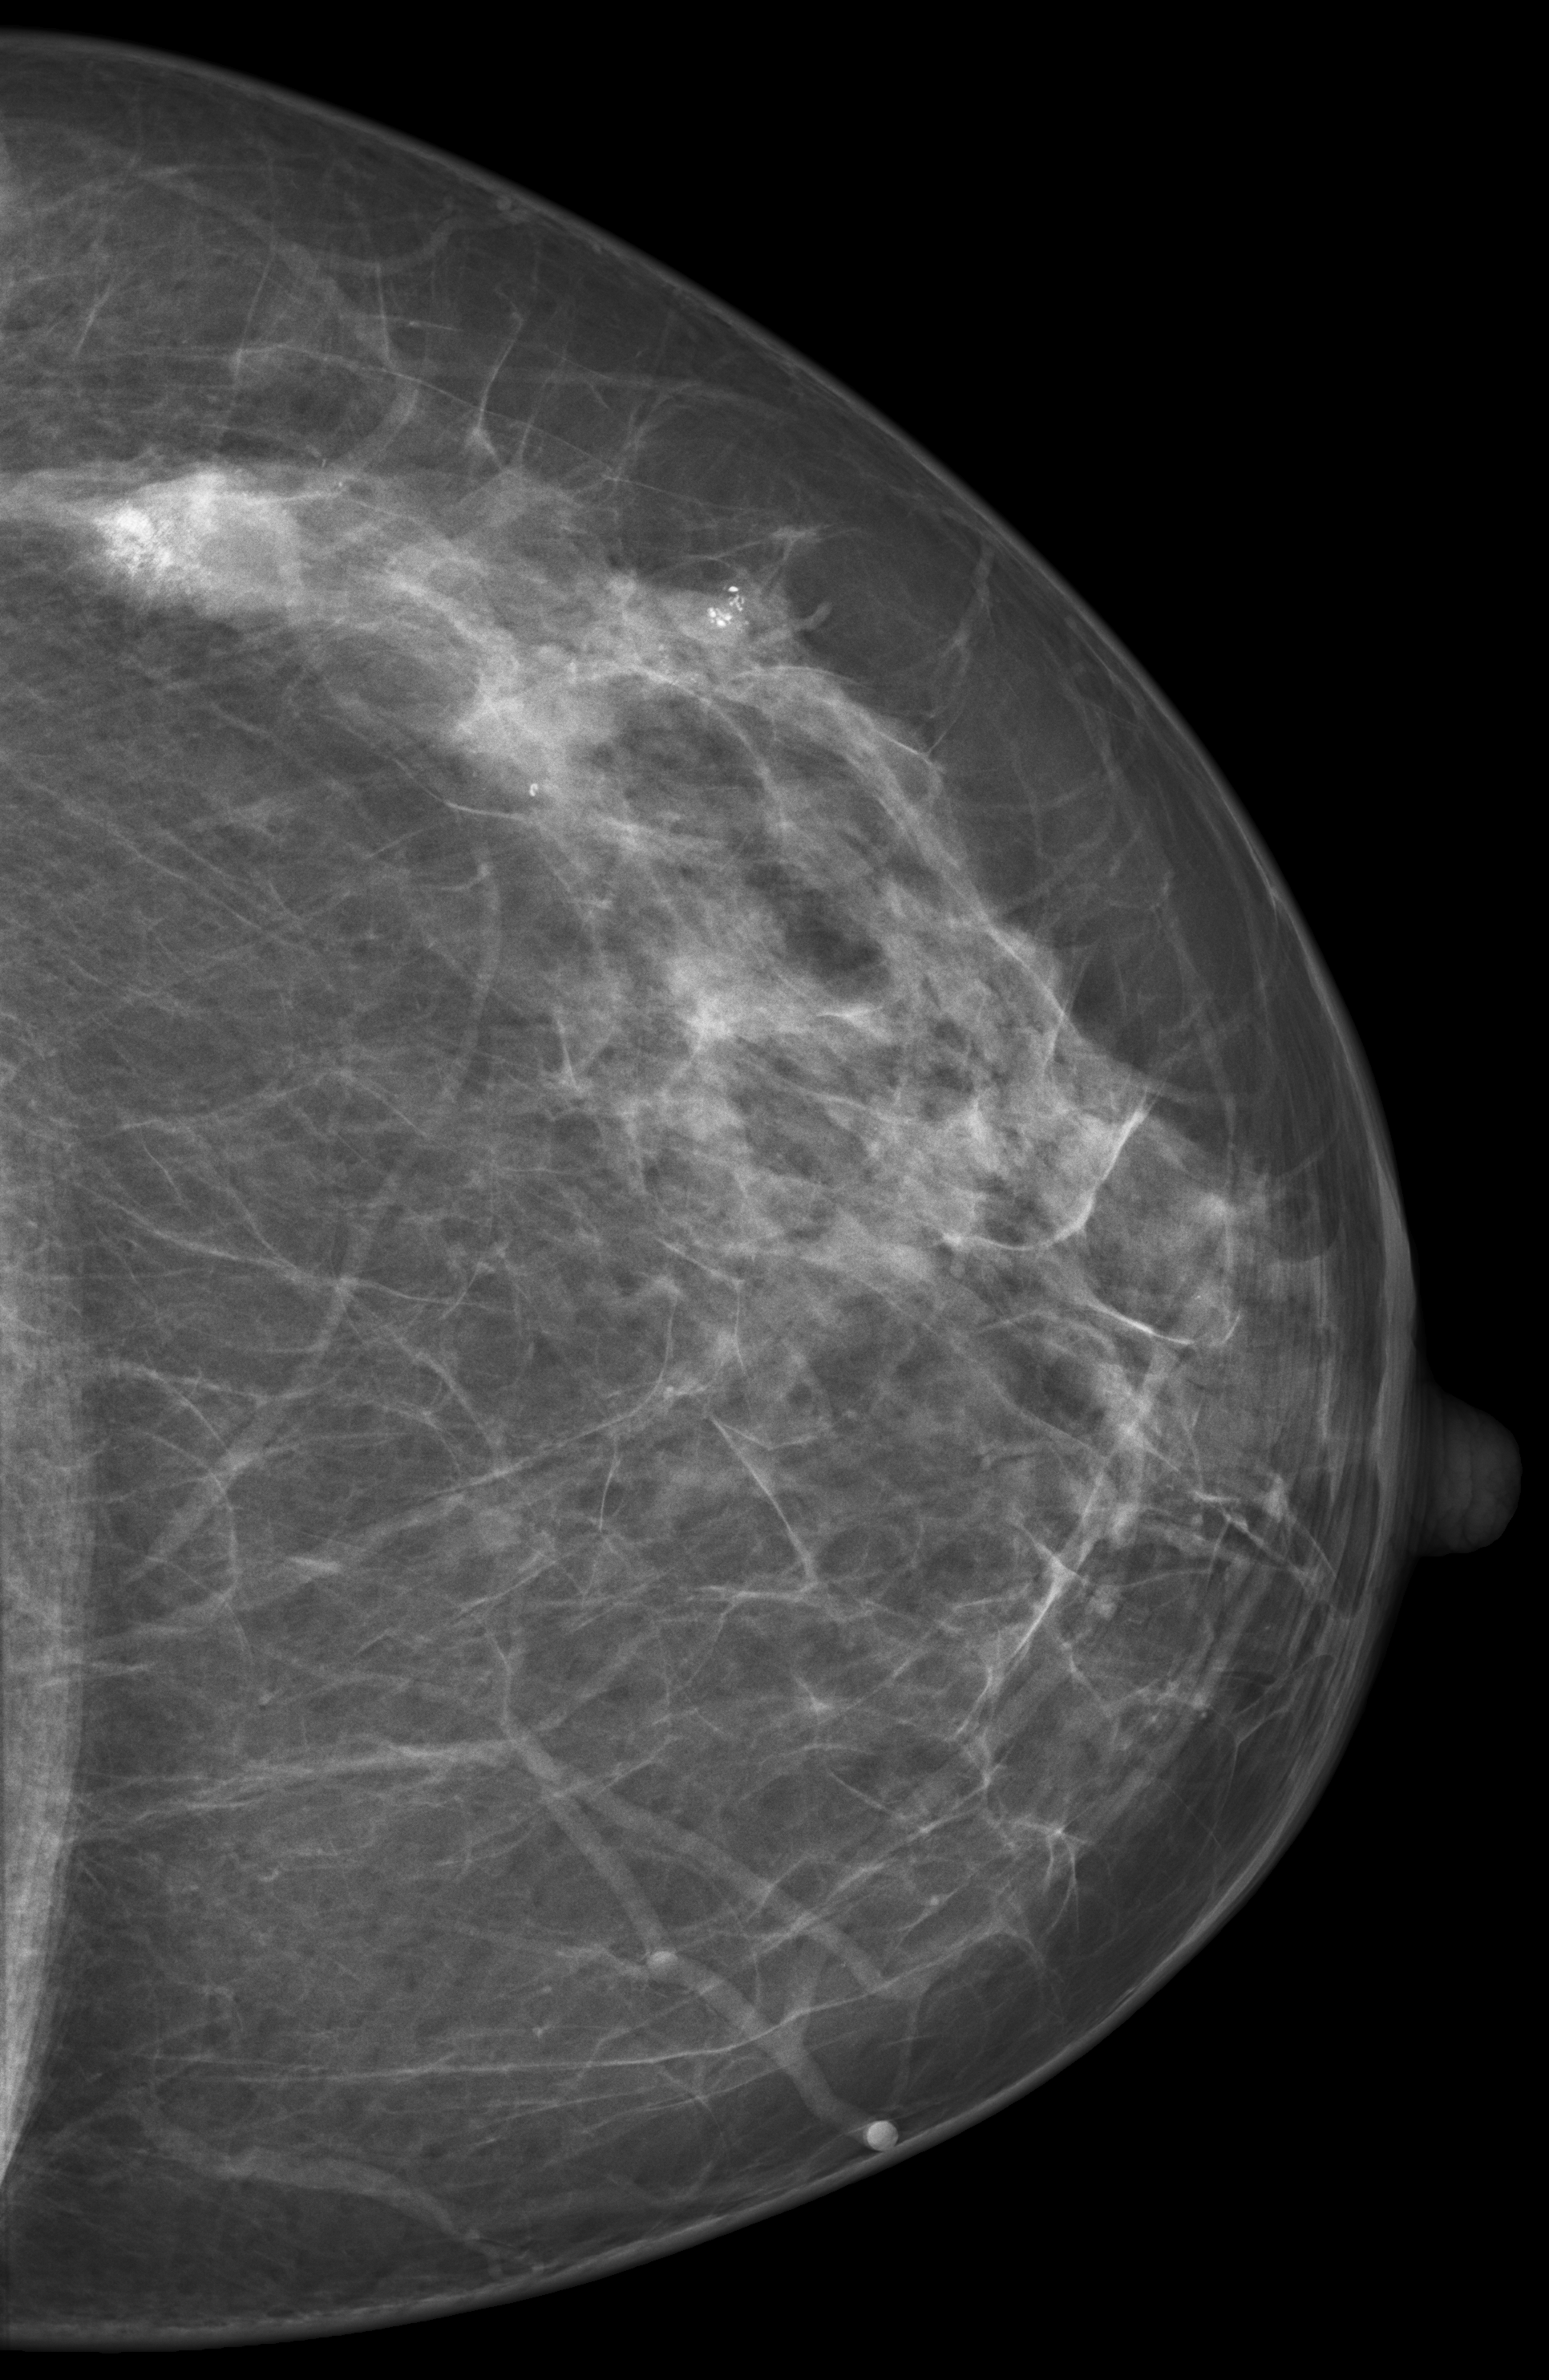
This is the CC view of the left breast.
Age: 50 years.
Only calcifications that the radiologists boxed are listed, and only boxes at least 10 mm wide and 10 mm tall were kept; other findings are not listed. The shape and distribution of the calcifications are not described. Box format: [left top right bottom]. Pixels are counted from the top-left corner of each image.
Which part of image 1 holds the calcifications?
In image 1, two boxes mark microcalcifications, at [87 460 311 633] and [638 567 763 685].
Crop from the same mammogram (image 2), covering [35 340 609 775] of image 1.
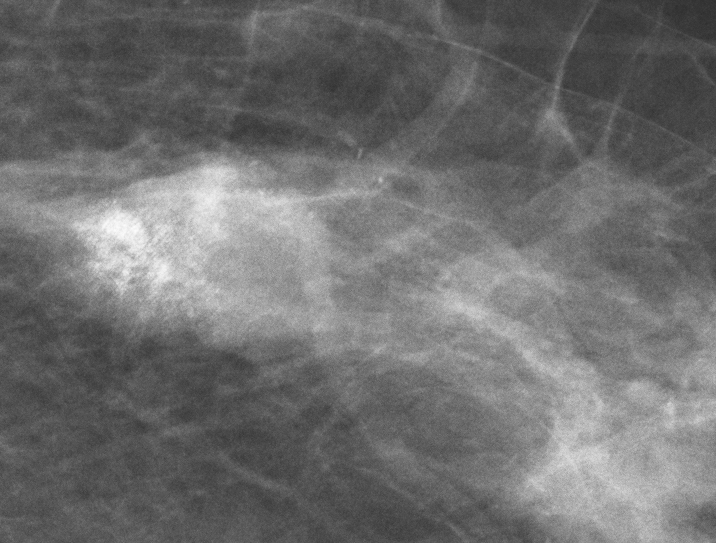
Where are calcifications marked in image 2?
Within this crop (image 2) the box around the marked calcifications lies at [64 150 344 366].
Image 2 contains the first of the boxes listed for image 1.
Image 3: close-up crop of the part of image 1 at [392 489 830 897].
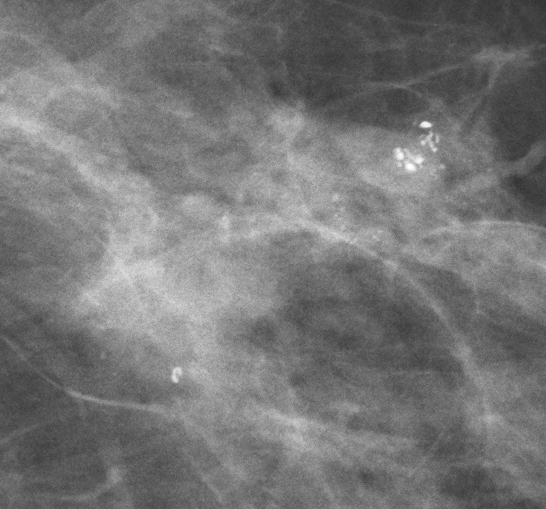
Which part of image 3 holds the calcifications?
Within this crop (image 3) the box around the marked calcifications lies at [307 97 463 244].
Image 3 contains the second of the boxes listed for image 1.